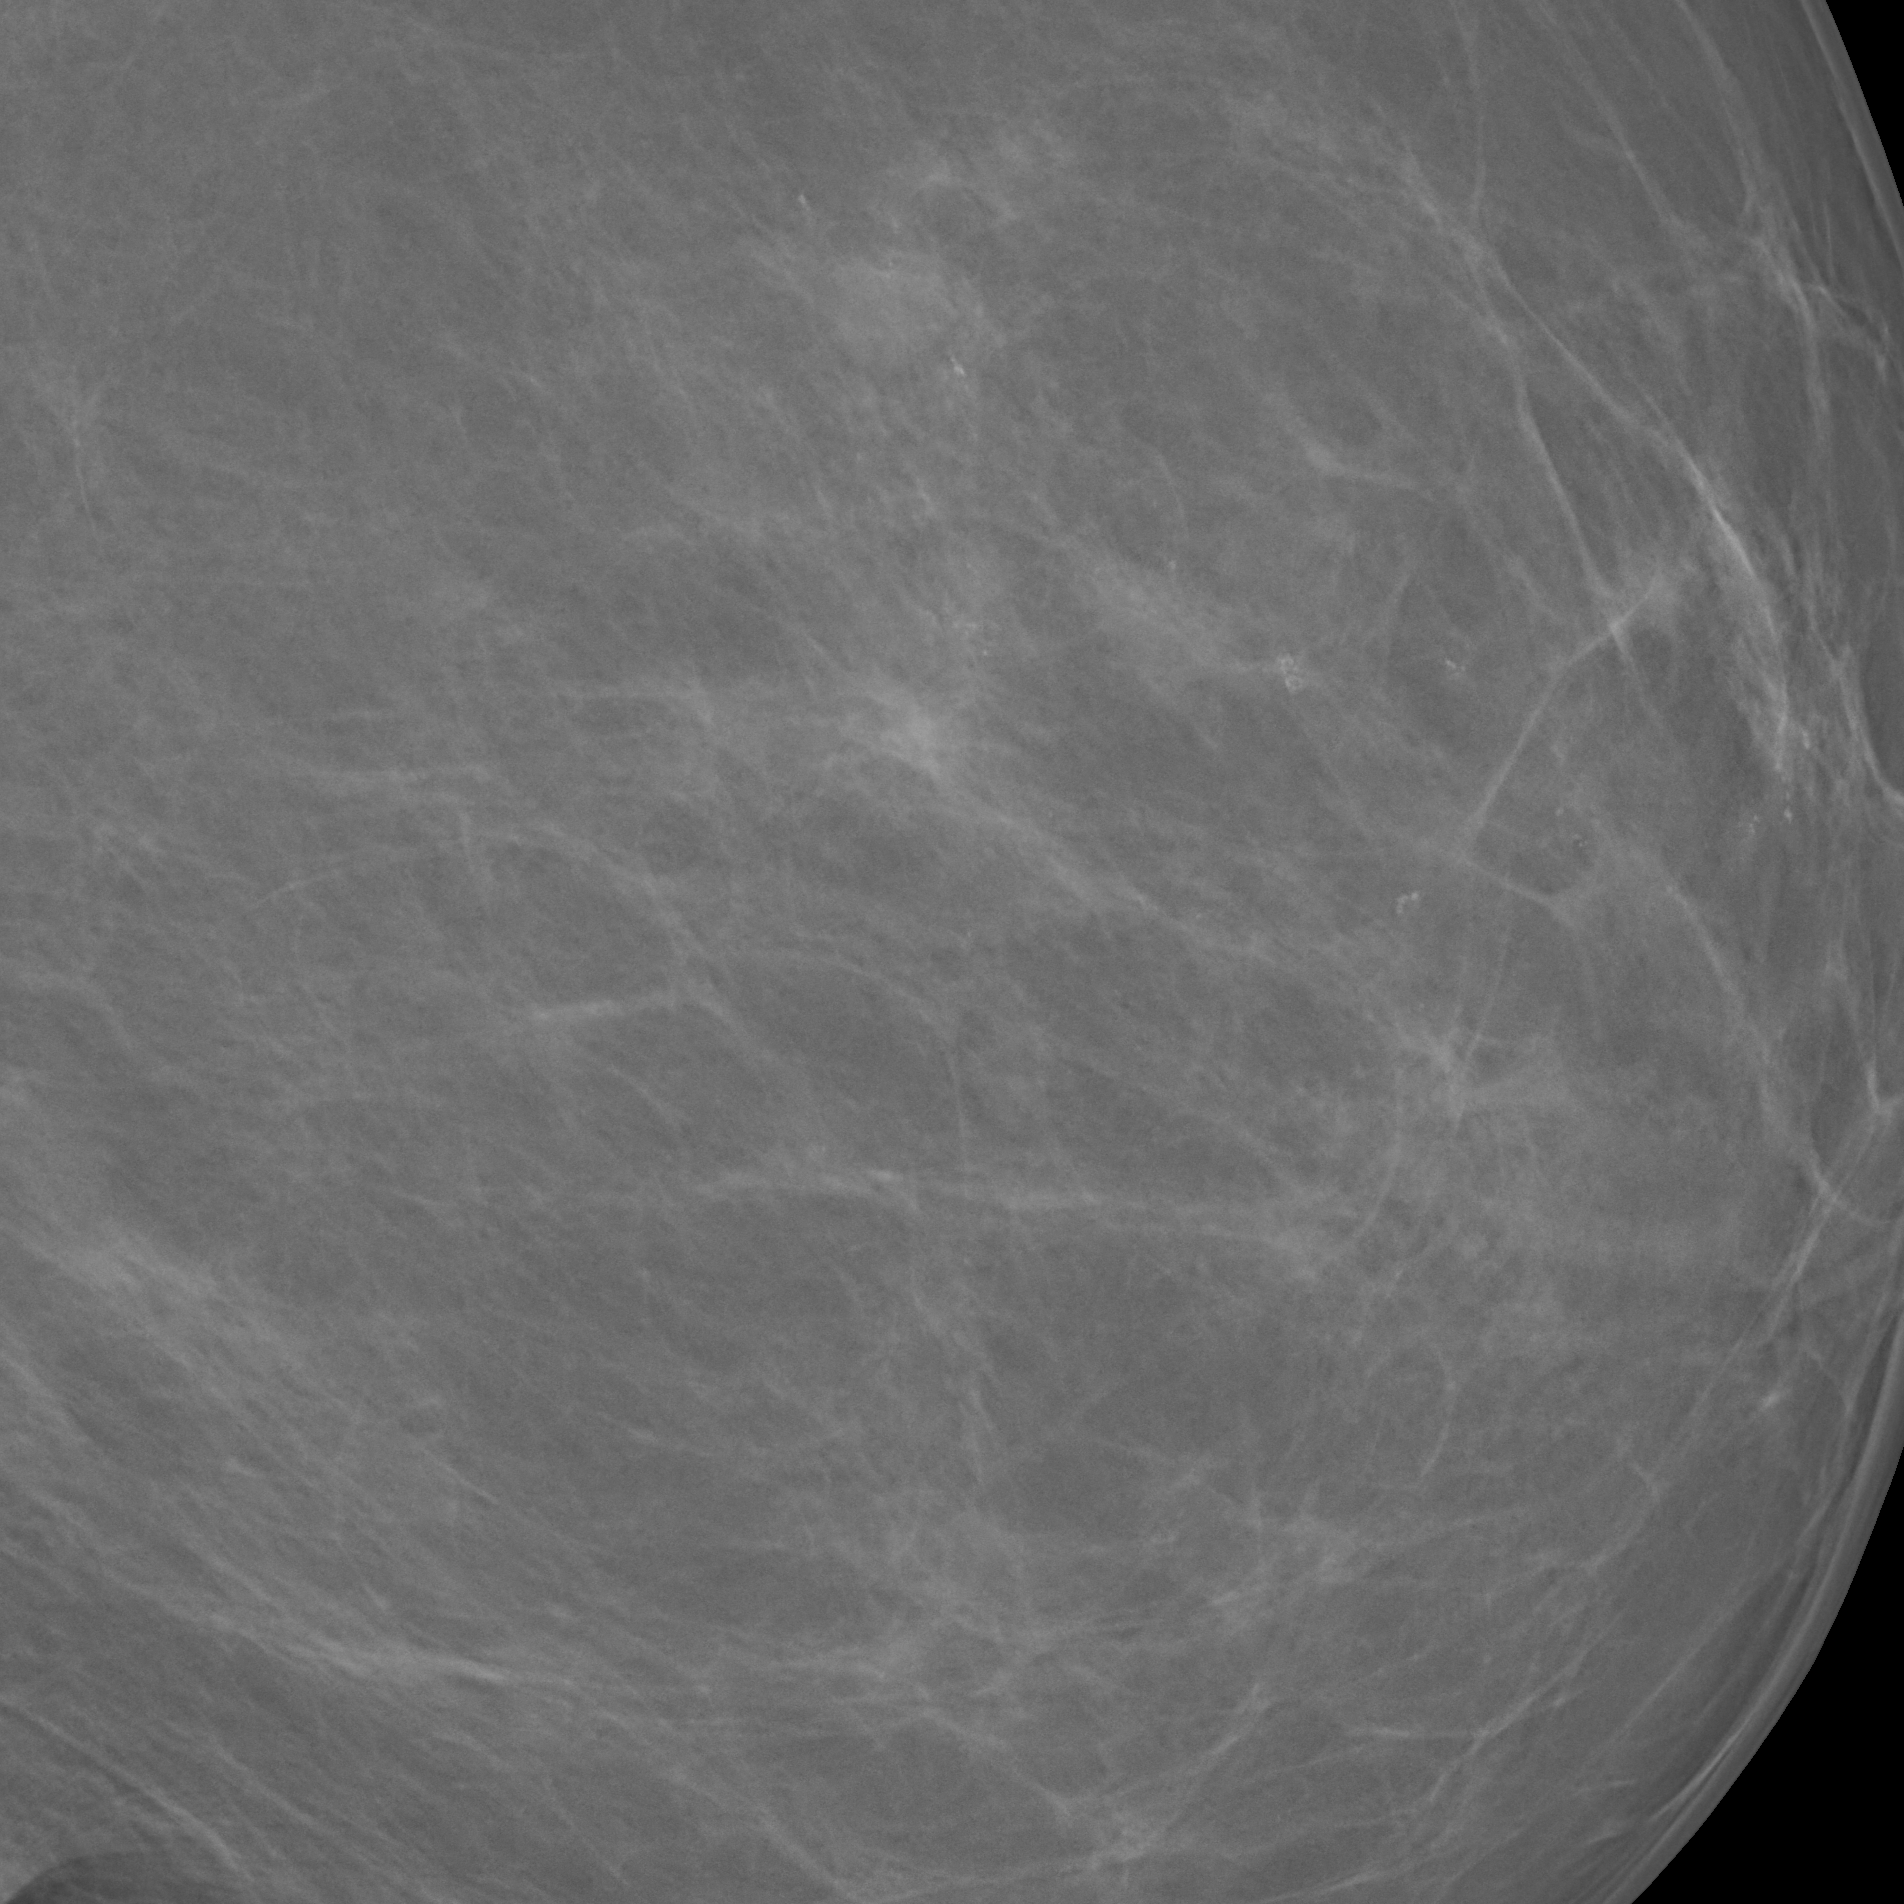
Cropped detail of a digital mammogram.
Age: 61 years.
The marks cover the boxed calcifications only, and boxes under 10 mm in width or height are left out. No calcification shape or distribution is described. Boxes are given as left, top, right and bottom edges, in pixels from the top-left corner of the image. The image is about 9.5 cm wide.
In the image, one box marks calcifications, at {"left": 763, "top": 158, "right": 1118, "bottom": 731}.
Size of the box: about 18 x 29 mm (width x height).